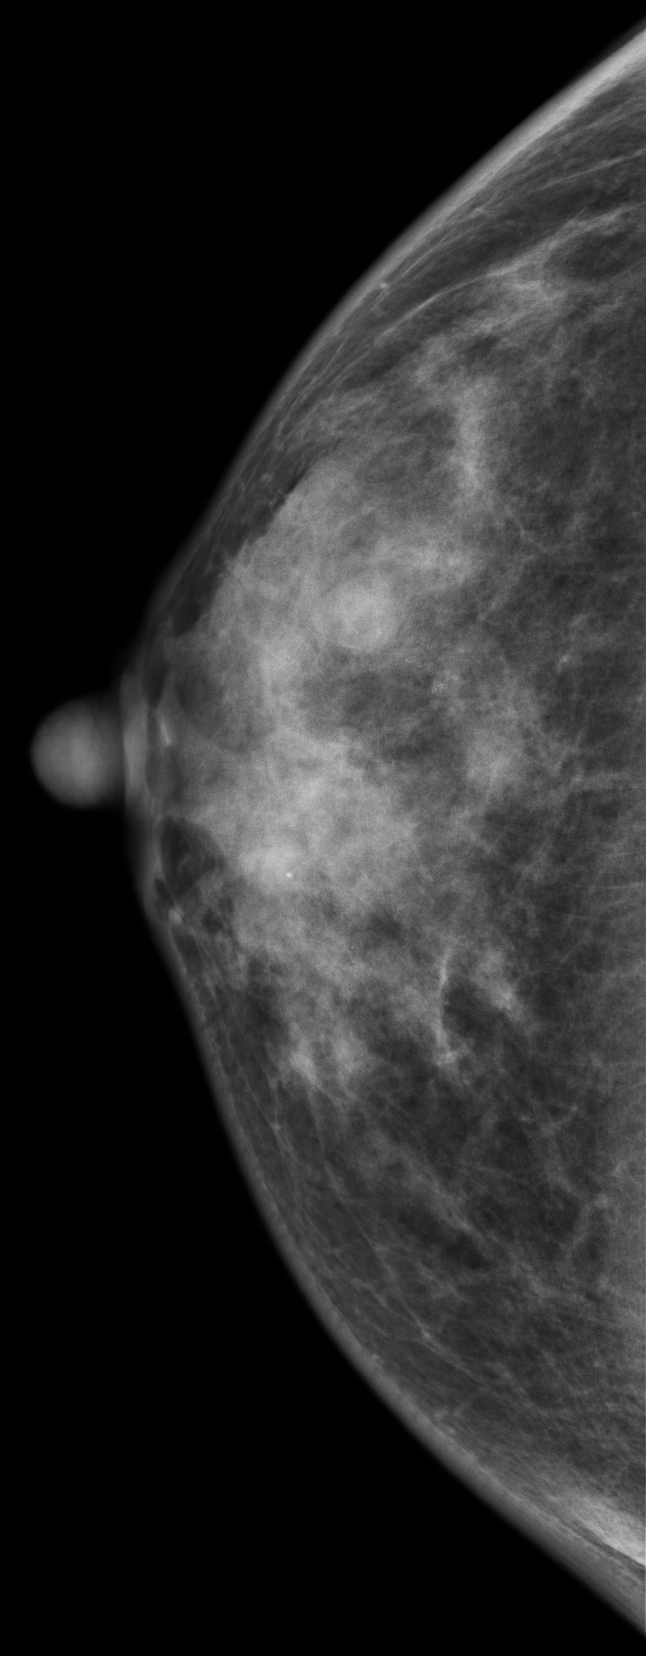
This is the craniocaudal view of the right breast.
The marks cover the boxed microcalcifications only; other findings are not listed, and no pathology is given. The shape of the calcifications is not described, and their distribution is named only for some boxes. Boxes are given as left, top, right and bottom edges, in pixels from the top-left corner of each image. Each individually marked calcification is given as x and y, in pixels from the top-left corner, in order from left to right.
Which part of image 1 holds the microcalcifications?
In image 1, one box marks microcalcifications, at (left=389, top=639, right=485, bottom=722).
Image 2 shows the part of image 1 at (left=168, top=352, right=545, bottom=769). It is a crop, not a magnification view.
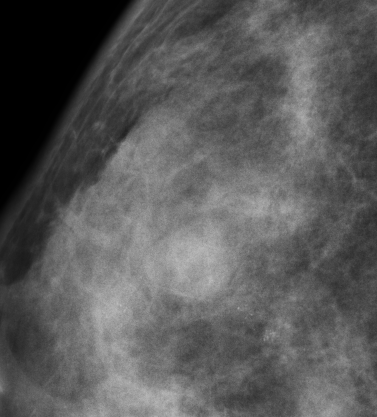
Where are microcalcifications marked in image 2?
In image 2, the box around the marked calcifications lies at (left=221, top=287, right=317, bottom=370).
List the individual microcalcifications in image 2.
The radiologists marked 9 calcifications individually in image 2, at (x=238, y=308), (x=243, y=322), (x=246, y=305), (x=246, y=318), (x=251, y=314), (x=254, y=329), (x=267, y=337), (x=273, y=333), (x=304, y=349).